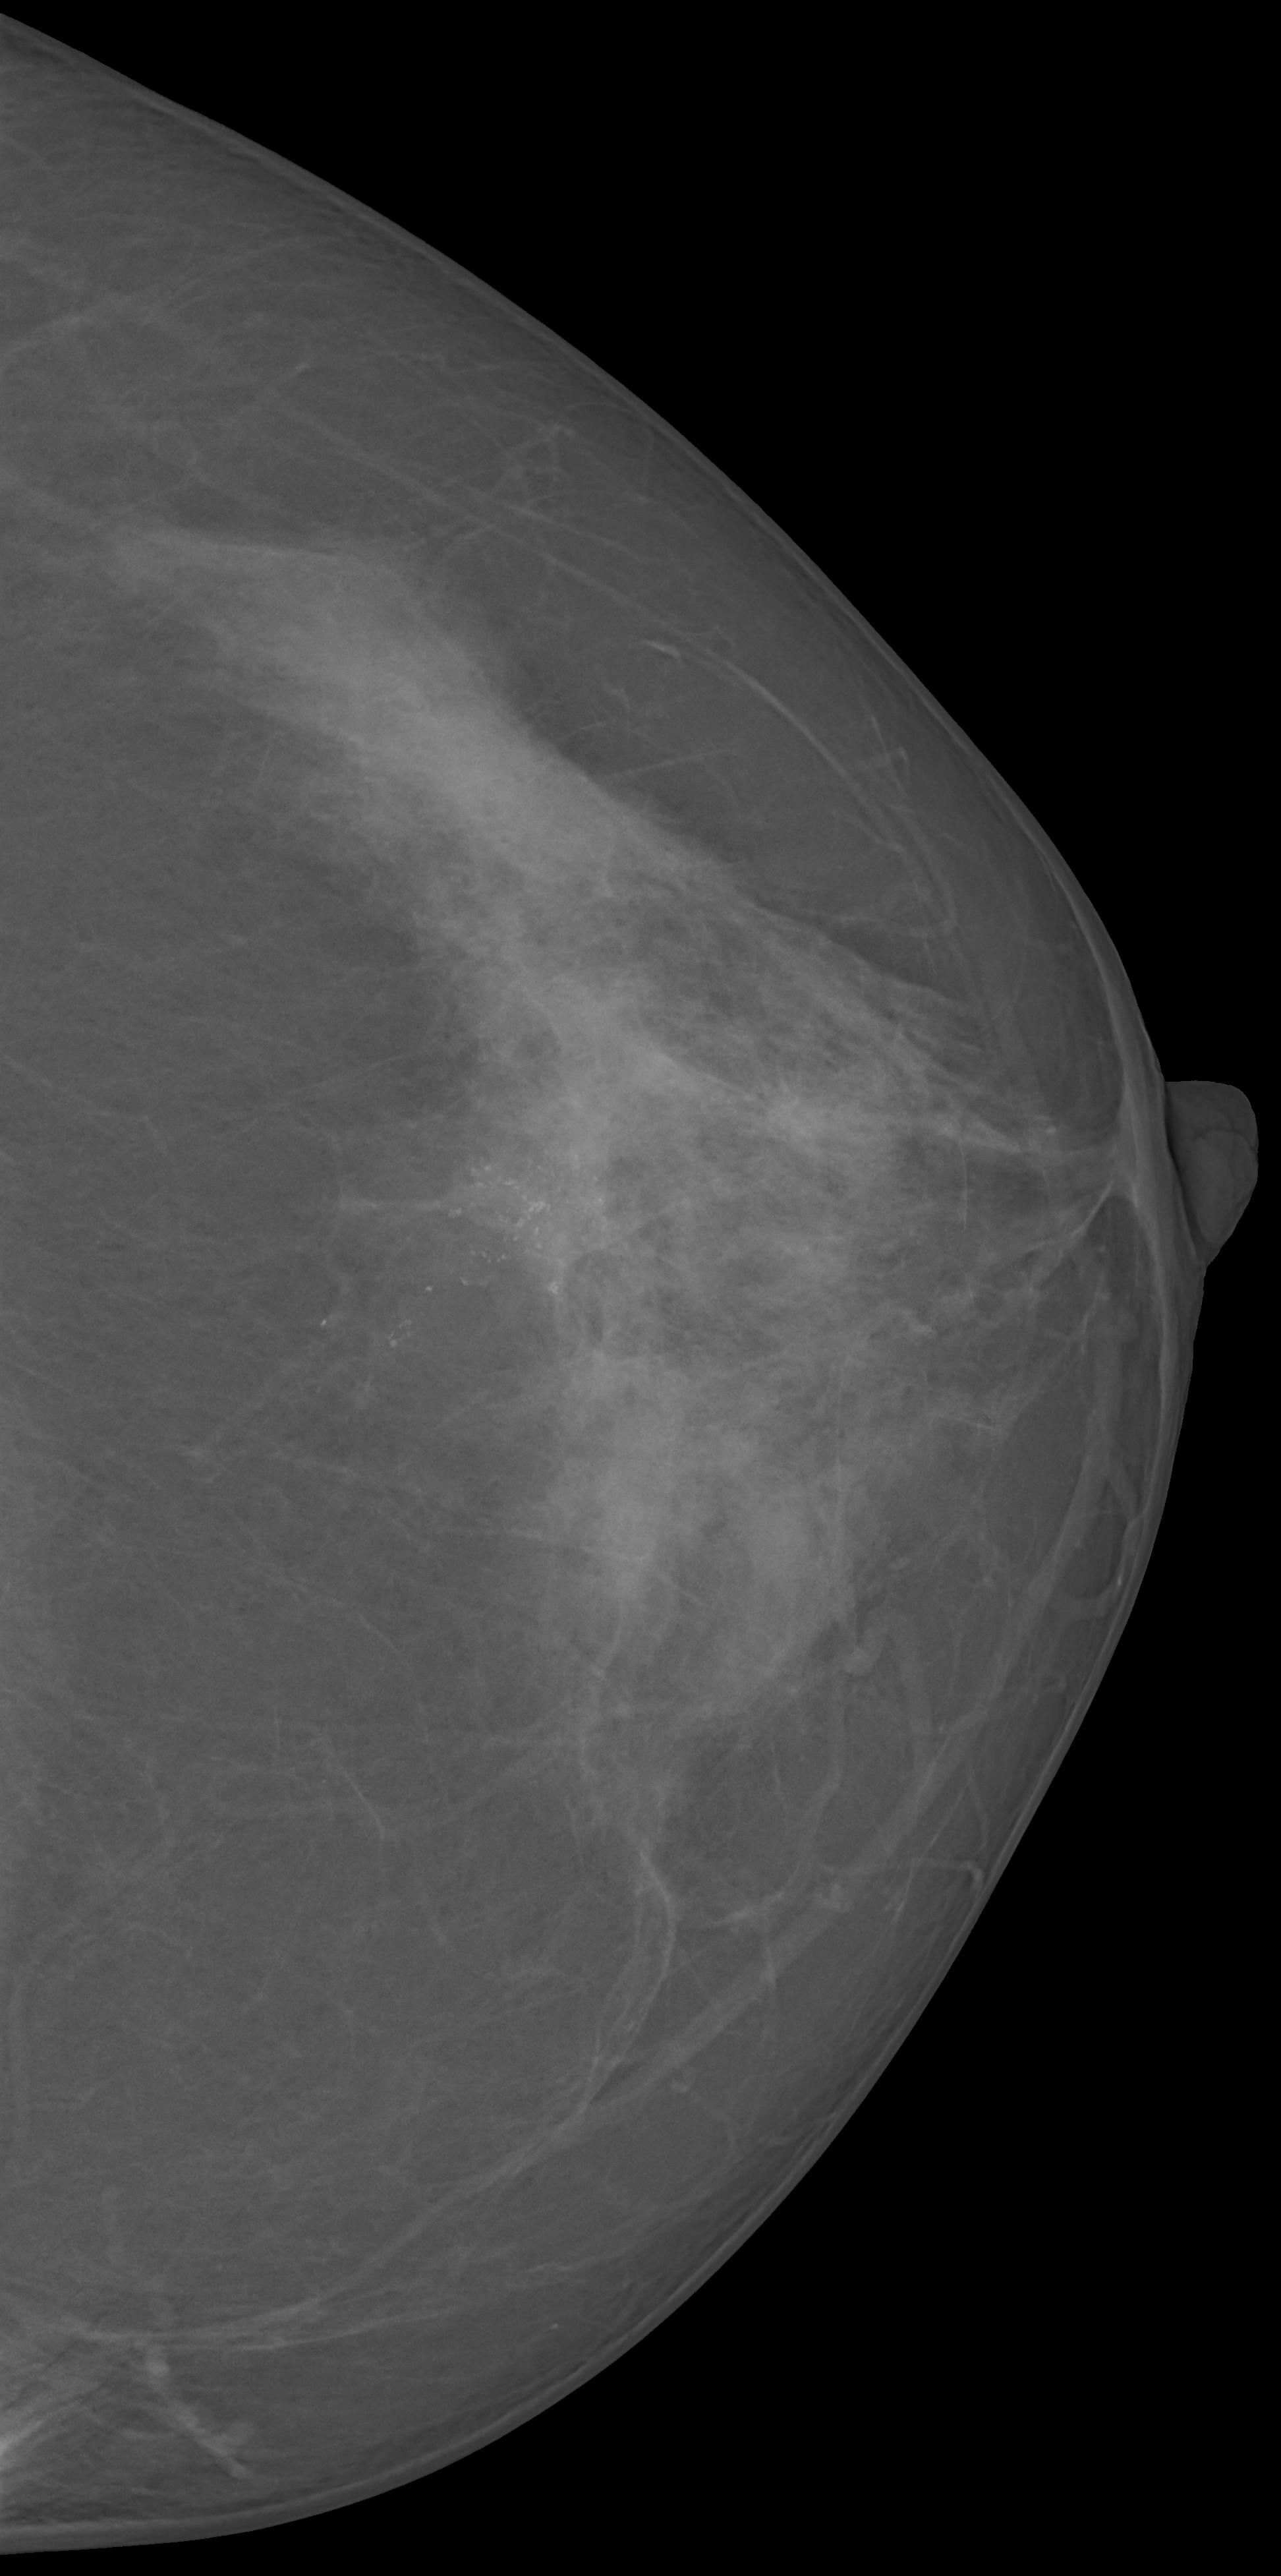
CC view, left breast, digital mammogram.
Mammography unit: Philips.
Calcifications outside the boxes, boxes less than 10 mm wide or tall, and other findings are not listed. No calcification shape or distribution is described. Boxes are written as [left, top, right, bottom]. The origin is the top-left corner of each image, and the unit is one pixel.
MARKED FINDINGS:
Microcalcifications are marked in image 1 (one box): [316, 1153, 615, 1349].
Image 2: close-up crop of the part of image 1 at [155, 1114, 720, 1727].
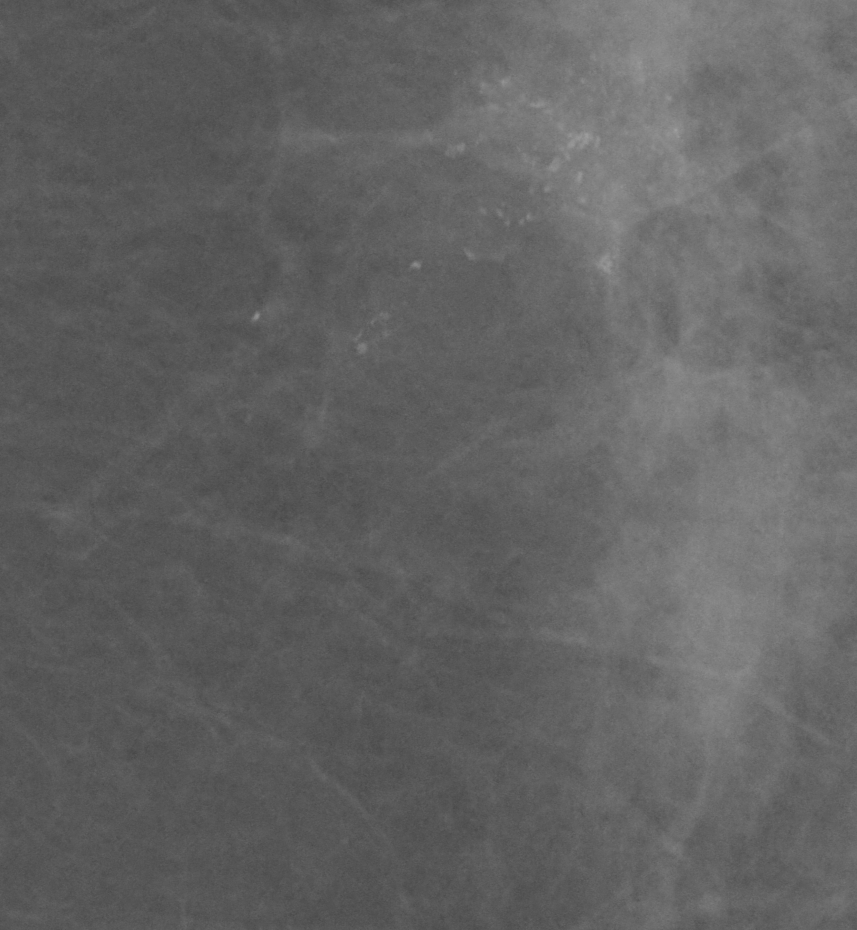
In image 2, one box marks microcalcifications, at [245, 59, 699, 357].